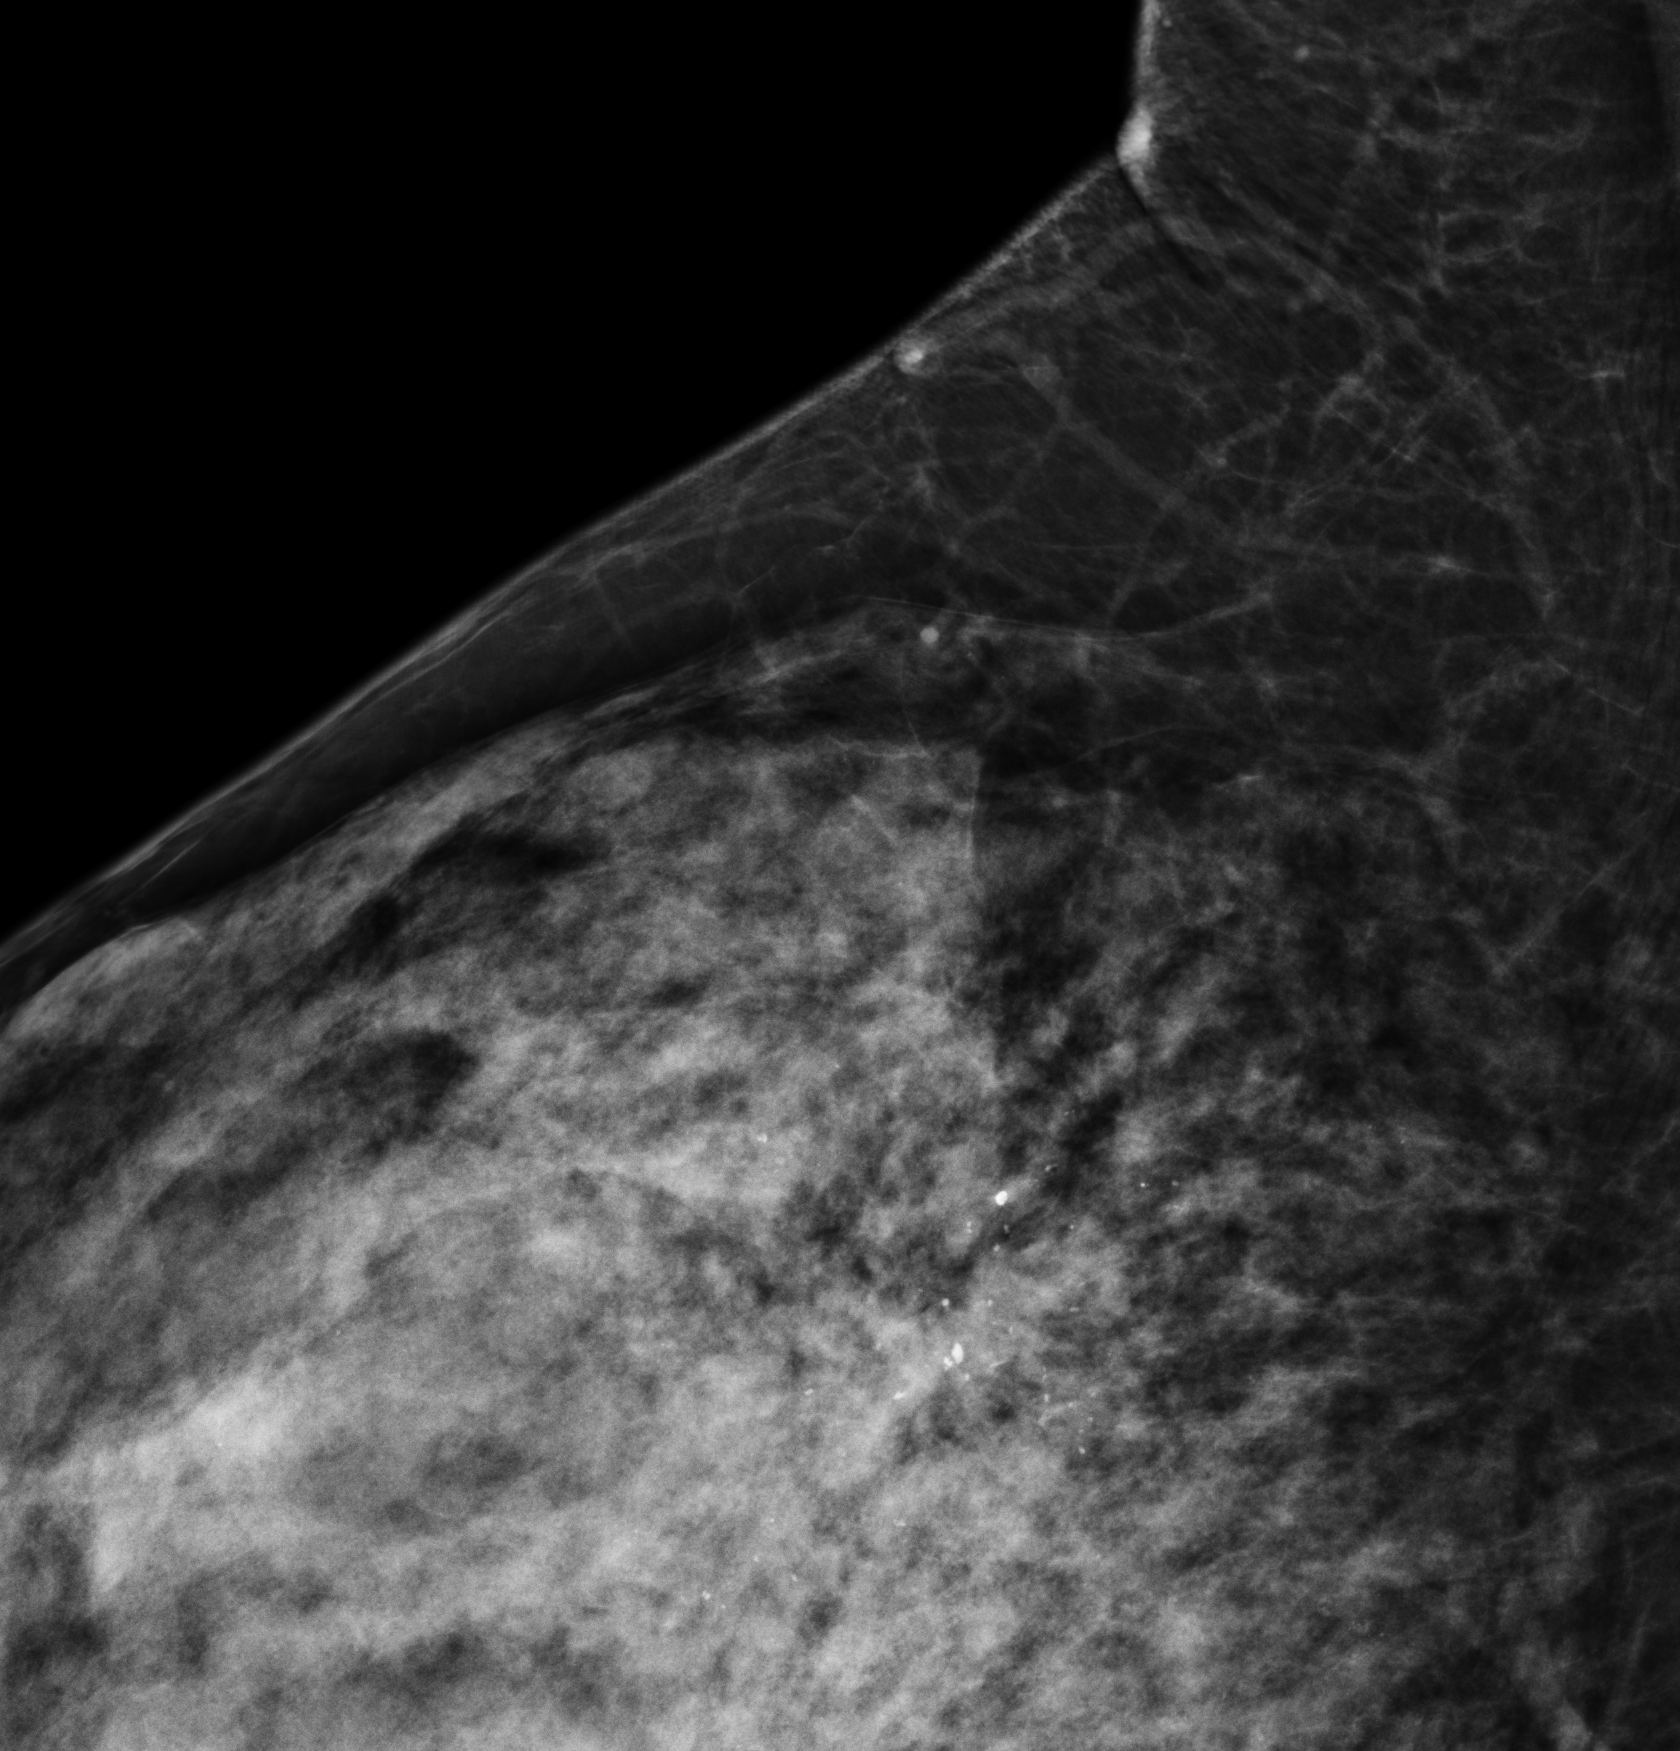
Cropped detail of a digital mammogram.
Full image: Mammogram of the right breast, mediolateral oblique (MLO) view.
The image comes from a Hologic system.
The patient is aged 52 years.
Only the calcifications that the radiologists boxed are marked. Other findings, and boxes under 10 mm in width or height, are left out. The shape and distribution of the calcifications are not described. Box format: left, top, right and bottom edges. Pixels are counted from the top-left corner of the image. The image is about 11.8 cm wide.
In the image, one box marks calcifications, at {"left": 689, "top": 1091, "right": 1238, "bottom": 1563}.
The box measures about 38 x 33 mm (width x height).